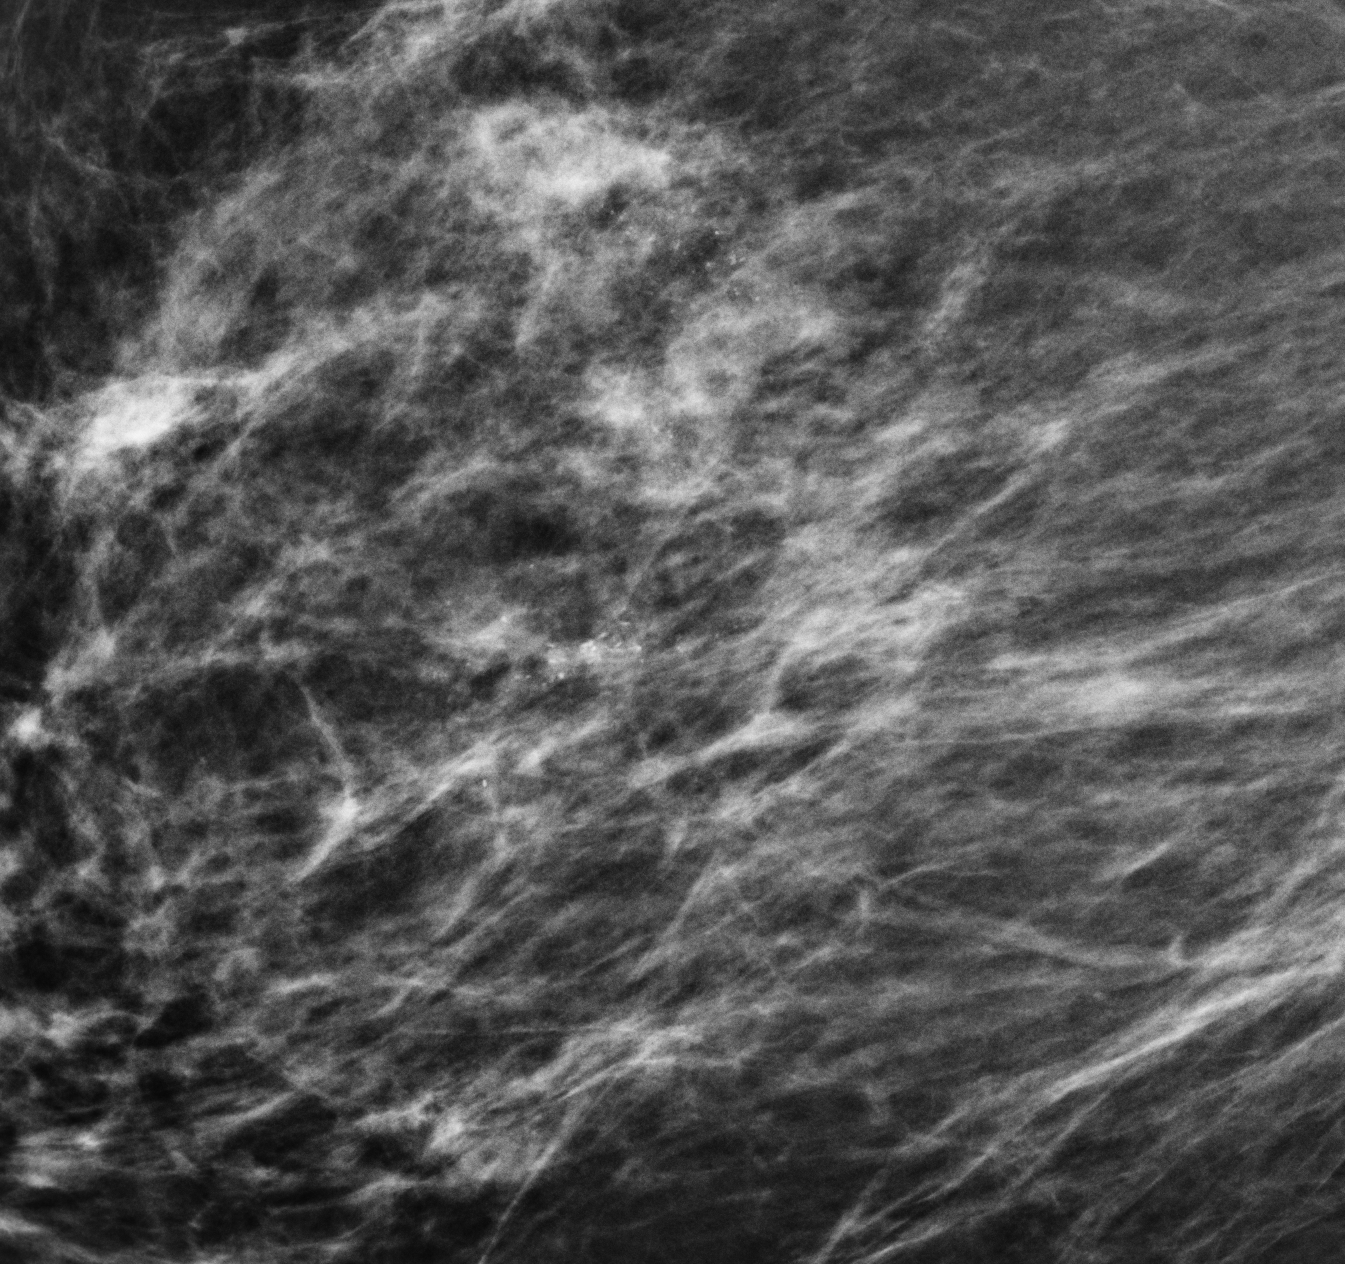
Cropped detail of a digital mammogram.
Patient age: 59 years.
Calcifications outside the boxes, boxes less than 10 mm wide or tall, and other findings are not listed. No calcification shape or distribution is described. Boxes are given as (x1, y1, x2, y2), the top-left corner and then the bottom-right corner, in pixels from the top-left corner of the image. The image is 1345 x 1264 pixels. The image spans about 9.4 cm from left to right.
In the image, two boxes mark microcalcifications, at (433, 561, 677, 747) and (473, 111, 825, 476).
The boxes measure about 17 x 13 mm and 25 x 26 mm (width x height).